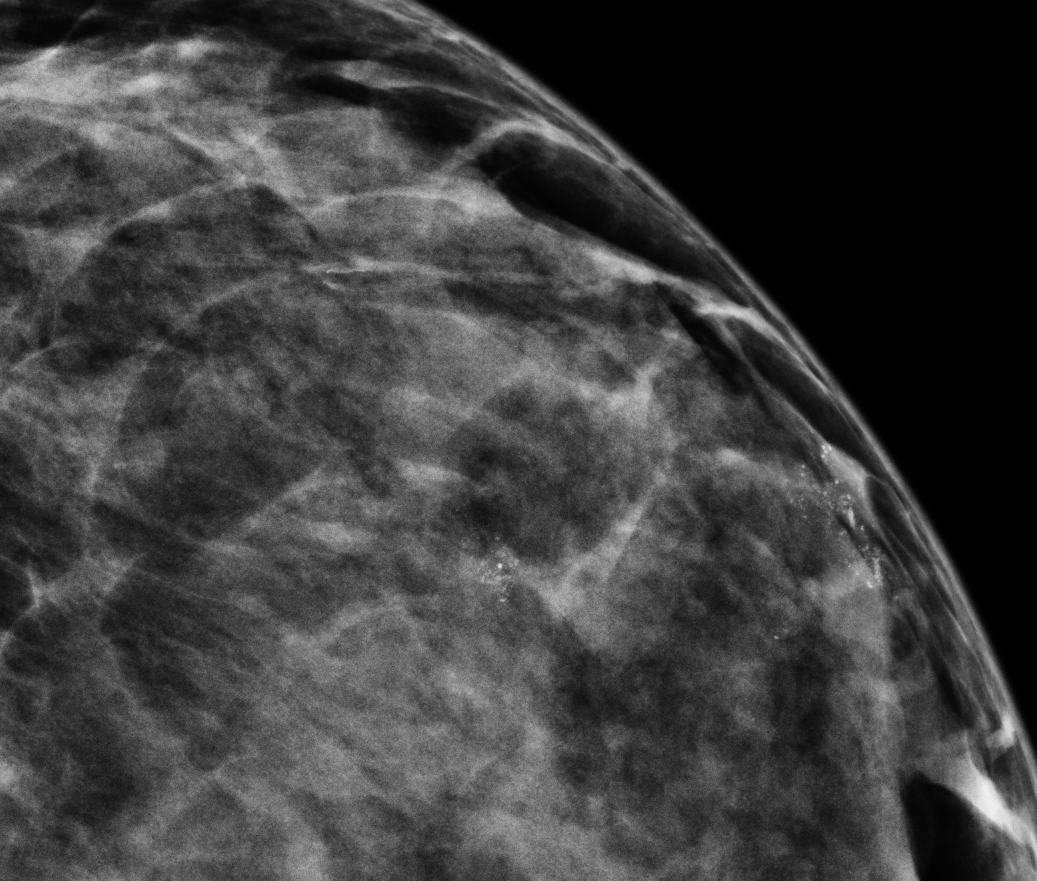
Close-up crop from a mammogram.
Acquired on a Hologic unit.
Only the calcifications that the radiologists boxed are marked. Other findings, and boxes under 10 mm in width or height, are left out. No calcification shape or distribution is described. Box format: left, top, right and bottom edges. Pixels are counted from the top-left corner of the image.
The radiologists marked calcifications: (left=720, top=395, right=926, bottom=670).